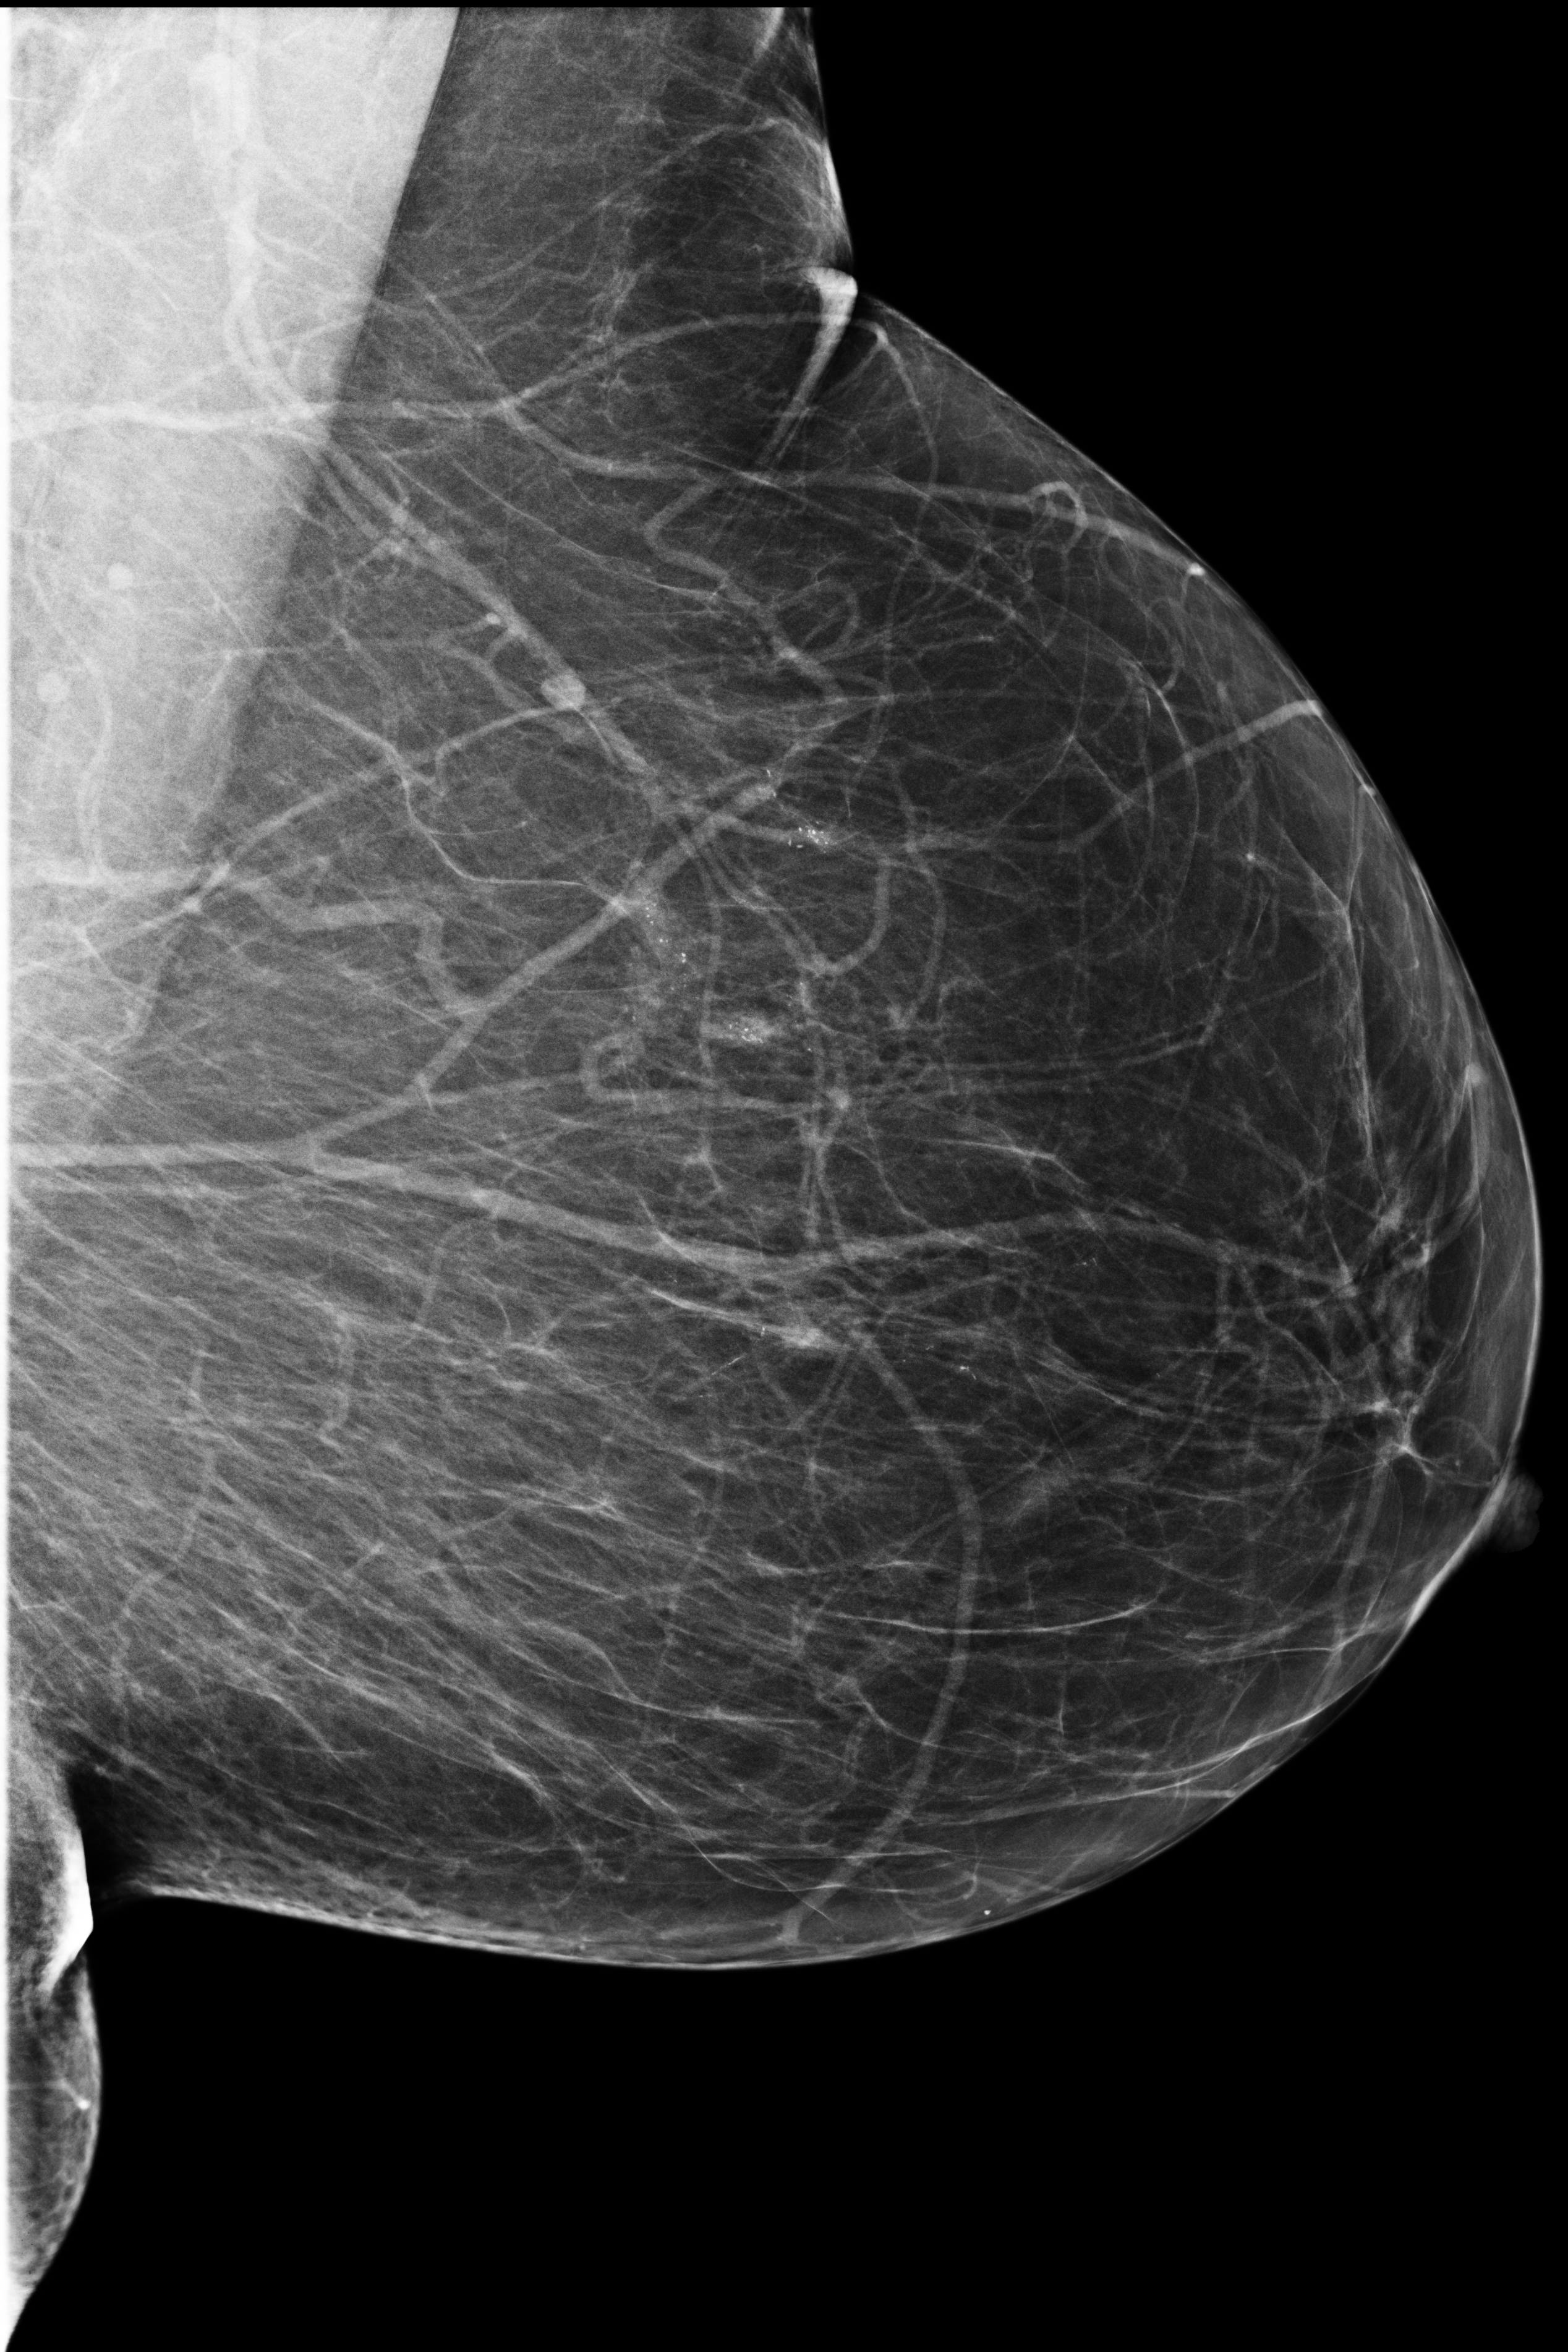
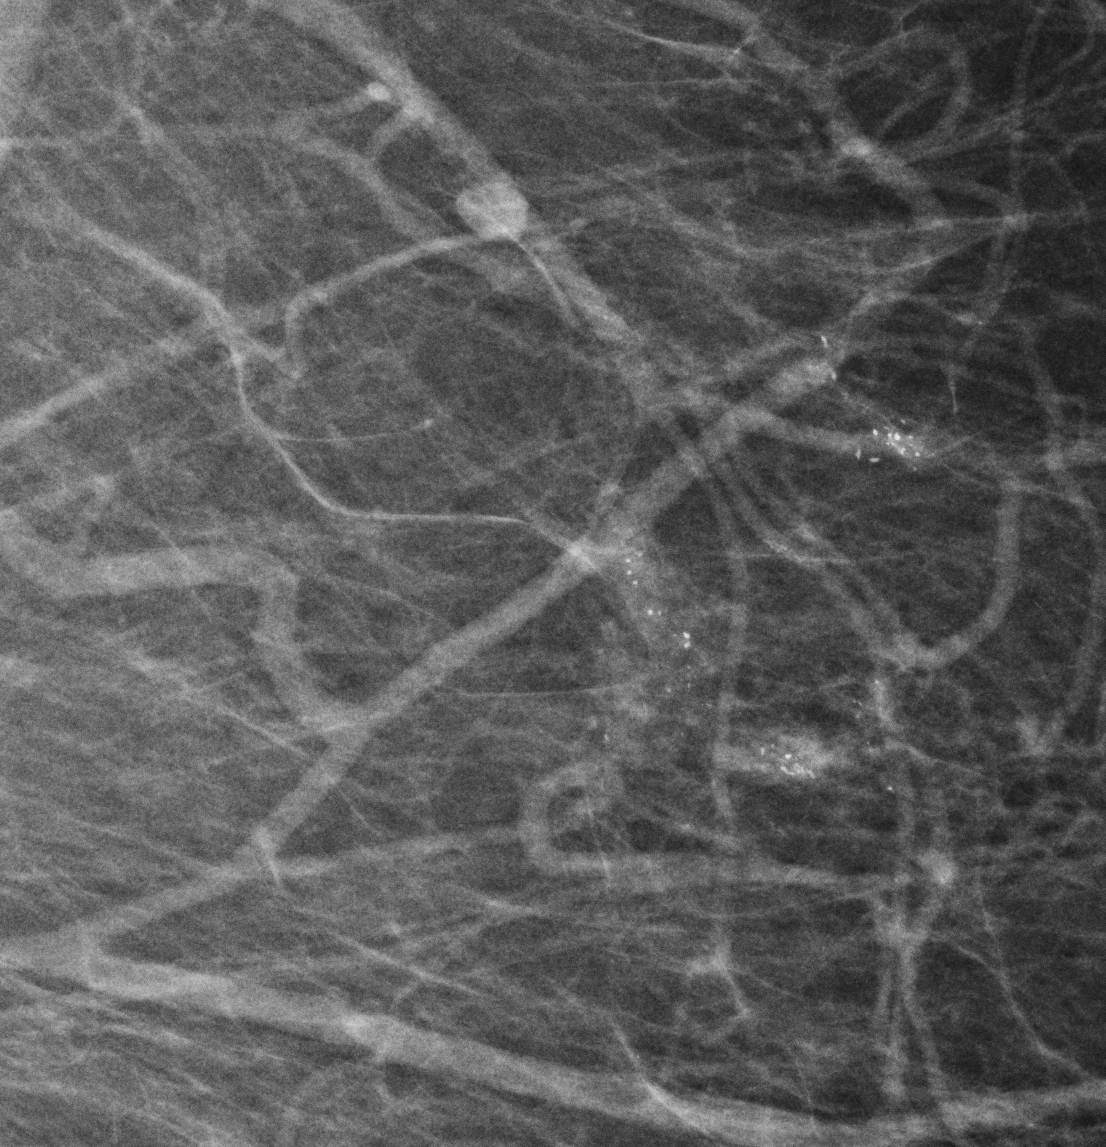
This is the mediolateral oblique (MLO) view of the left breast.
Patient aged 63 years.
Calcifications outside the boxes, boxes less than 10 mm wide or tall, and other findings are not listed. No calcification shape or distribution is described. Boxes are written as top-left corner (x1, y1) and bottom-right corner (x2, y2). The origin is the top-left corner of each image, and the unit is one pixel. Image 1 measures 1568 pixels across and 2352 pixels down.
Marked in image 1: calcifications, at {"x1": 613, "y1": 850, "x2": 779, "y2": 1050} and {"x1": 744, "y1": 751, "x2": 854, "y2": 856}.
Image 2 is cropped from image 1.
Calcifications are marked in image 2 (two boxes): {"x1": 572, "y1": 465, "x2": 841, "y2": 789} and {"x1": 785, "y1": 305, "x2": 963, "y2": 476}.